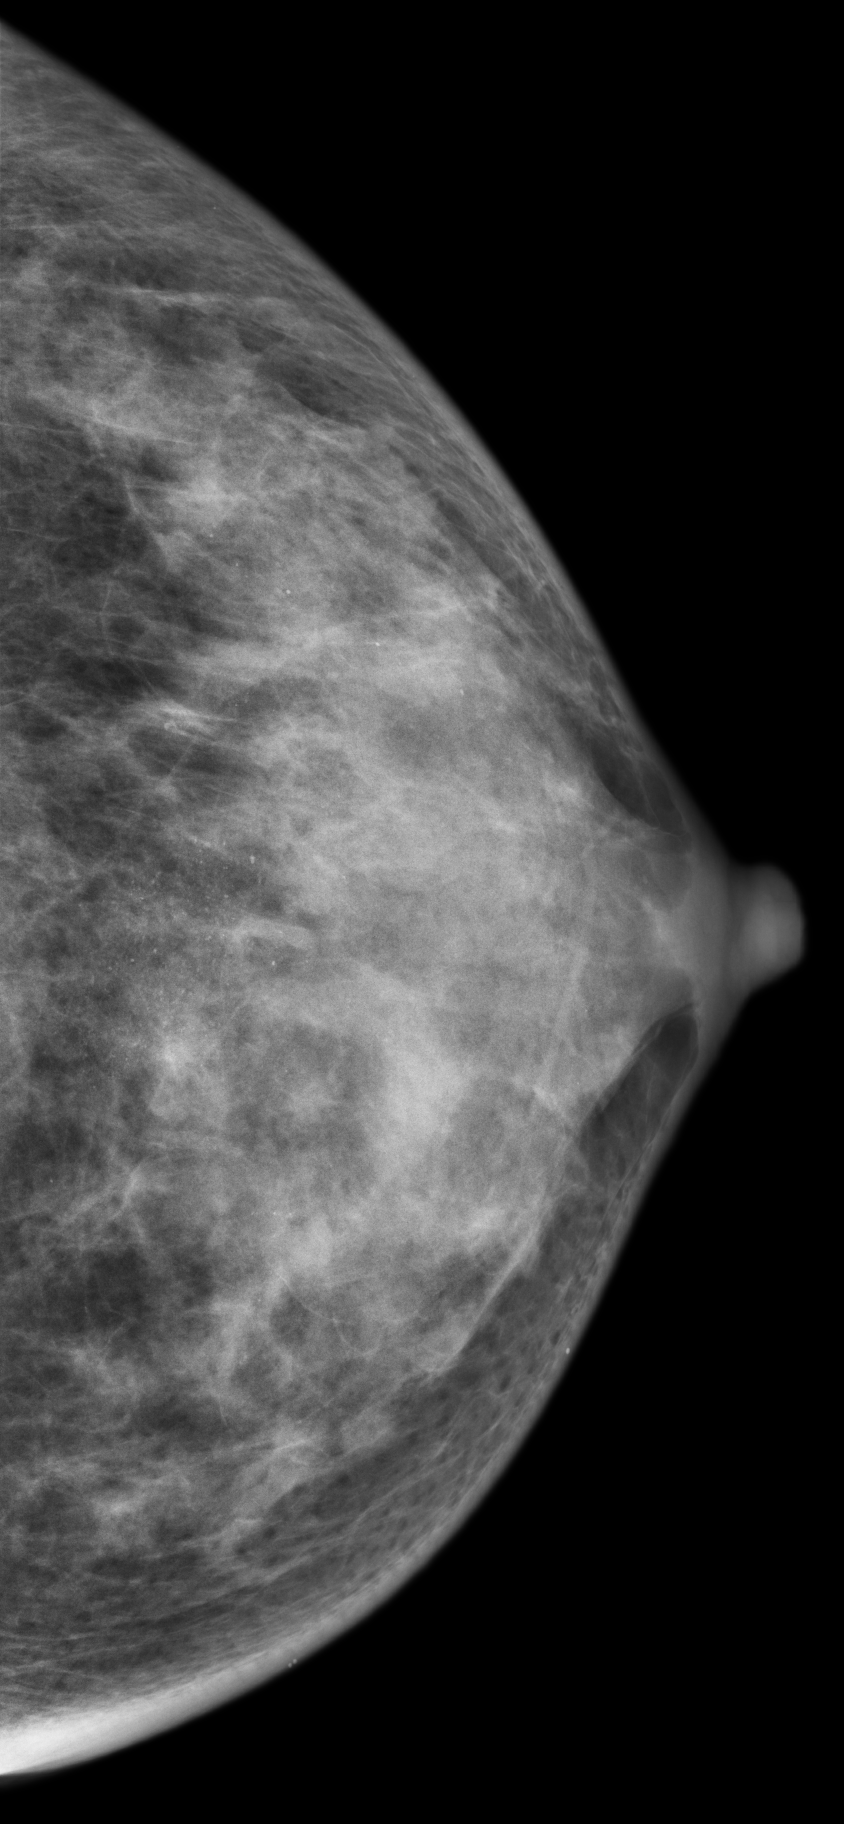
Left craniocaudal mammogram.
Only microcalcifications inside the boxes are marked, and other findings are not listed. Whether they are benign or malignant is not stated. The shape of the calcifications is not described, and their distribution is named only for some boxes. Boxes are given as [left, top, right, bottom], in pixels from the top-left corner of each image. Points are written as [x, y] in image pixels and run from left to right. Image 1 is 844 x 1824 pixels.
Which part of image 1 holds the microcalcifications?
In image 1, one box marks microcalcifications, at [4, 823, 353, 1095].
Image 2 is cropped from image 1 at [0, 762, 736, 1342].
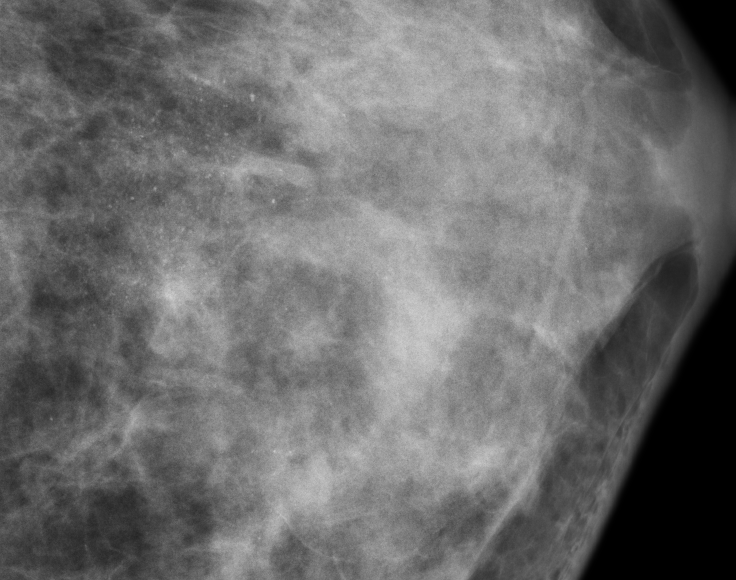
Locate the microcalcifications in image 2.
Within this crop (image 2) the box around the marked calcifications lies at [4, 61, 353, 333].
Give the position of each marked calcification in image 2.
46 individual microcalcifications are marked in image 2: [71, 129], [80, 143], [85, 292], [94, 325], [110, 206], [117, 201], [119, 266], [122, 283], [126, 297], [131, 132], [132, 119], [132, 198], [134, 282], [141, 136], [153, 119], [154, 131], [155, 188], [158, 111], [161, 230], [161, 237], [165, 260], [182, 229], [183, 151], [189, 125], [195, 77], [199, 89], [201, 100], [201, 303], [206, 147], [207, 81], [208, 124], [208, 135], [209, 175], [213, 129], [213, 199], [223, 173], [224, 81], [224, 106], [226, 134], [233, 156], [252, 96], [273, 201], [274, 227], [280, 170], [301, 179], [311, 185].